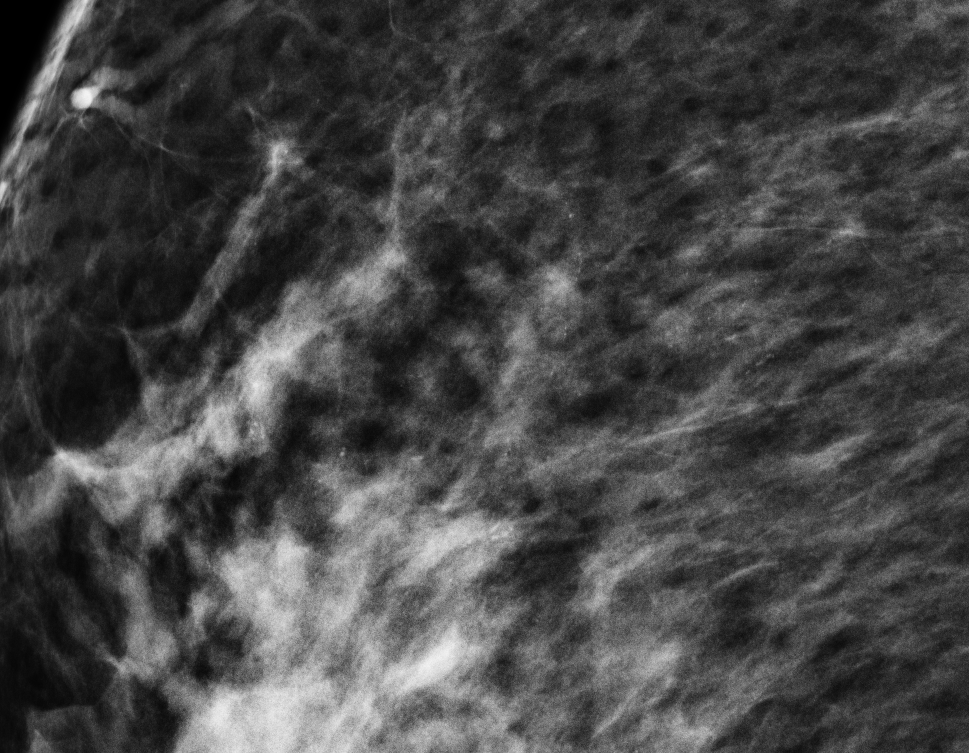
Part of a mammogram, cropped from the full view.
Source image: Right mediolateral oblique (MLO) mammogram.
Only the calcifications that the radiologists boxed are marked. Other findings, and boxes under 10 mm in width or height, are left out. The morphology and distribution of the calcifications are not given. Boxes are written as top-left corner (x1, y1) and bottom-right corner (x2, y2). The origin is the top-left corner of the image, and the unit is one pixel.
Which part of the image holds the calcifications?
In the image, one box marks microcalcifications, at {"x1": 503, "y1": 247, "x2": 796, "y2": 393}.